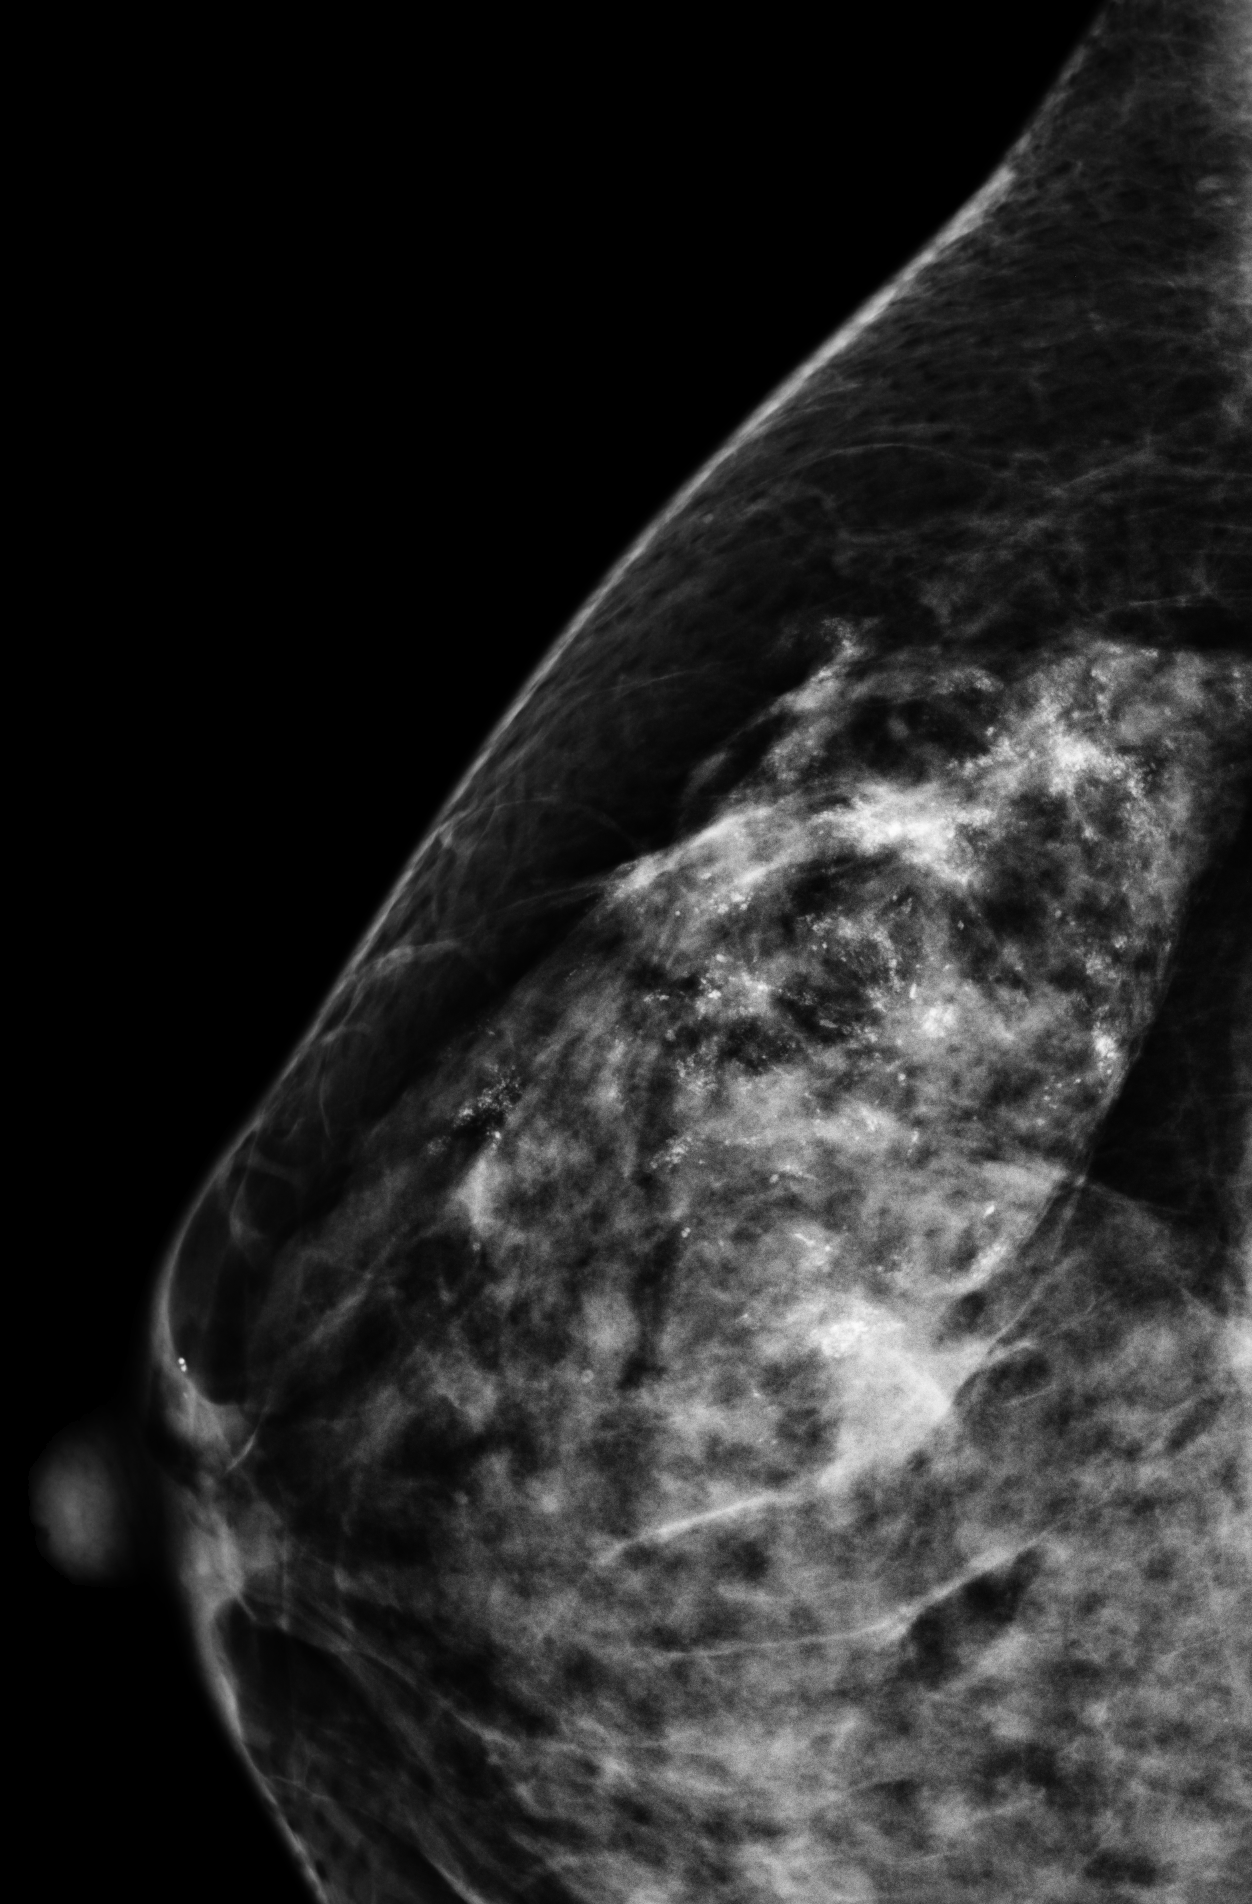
Cropped detail of a digital mammogram.
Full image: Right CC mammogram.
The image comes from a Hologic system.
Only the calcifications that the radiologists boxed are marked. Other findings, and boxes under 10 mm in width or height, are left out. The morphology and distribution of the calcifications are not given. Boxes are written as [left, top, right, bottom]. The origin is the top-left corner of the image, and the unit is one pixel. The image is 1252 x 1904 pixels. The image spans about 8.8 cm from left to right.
{"finding": "microcalcifications", "boxes": [[469, 616, 1252, 1474]], "box_sizes": ["55 x 60 mm"]}